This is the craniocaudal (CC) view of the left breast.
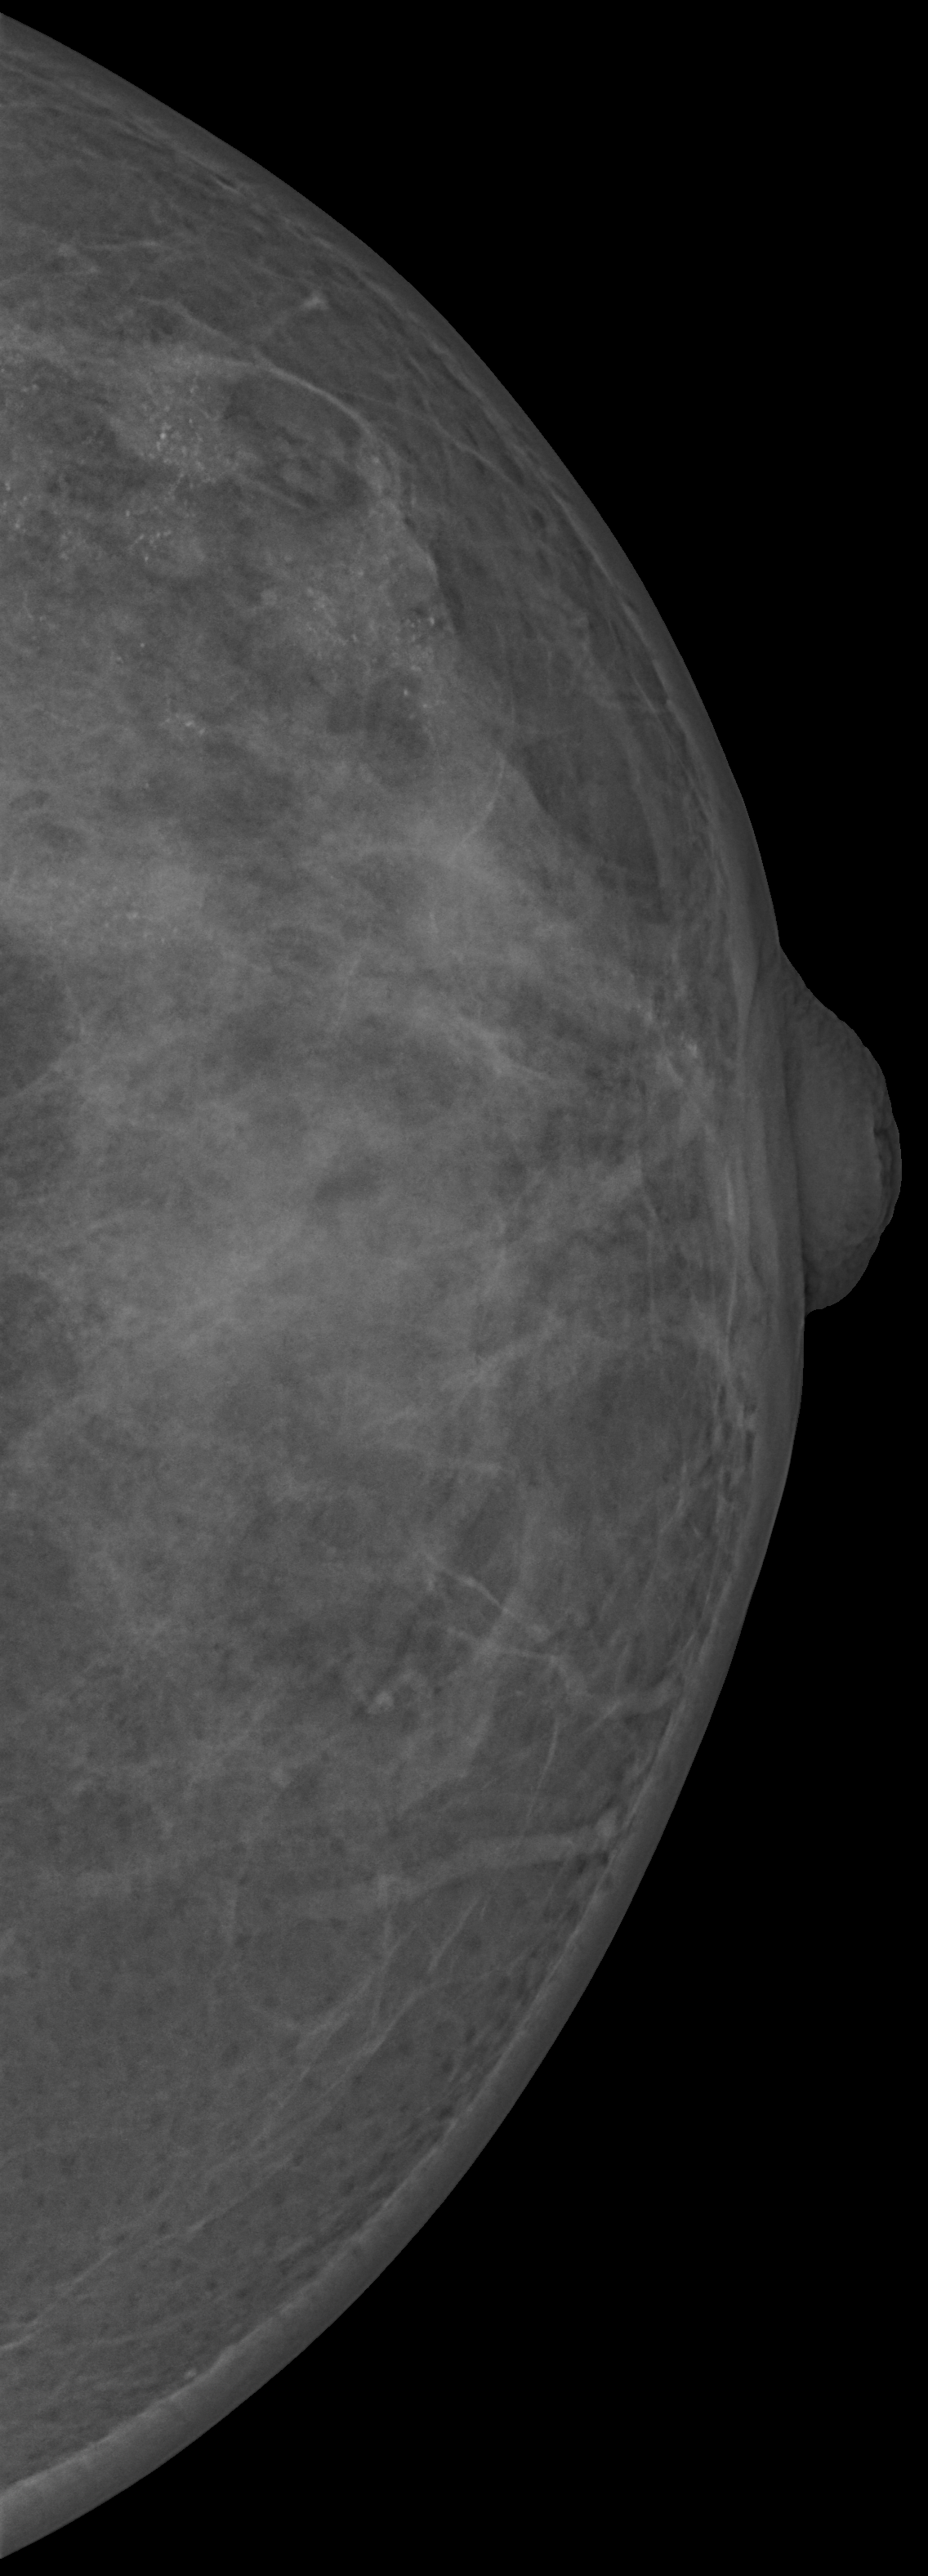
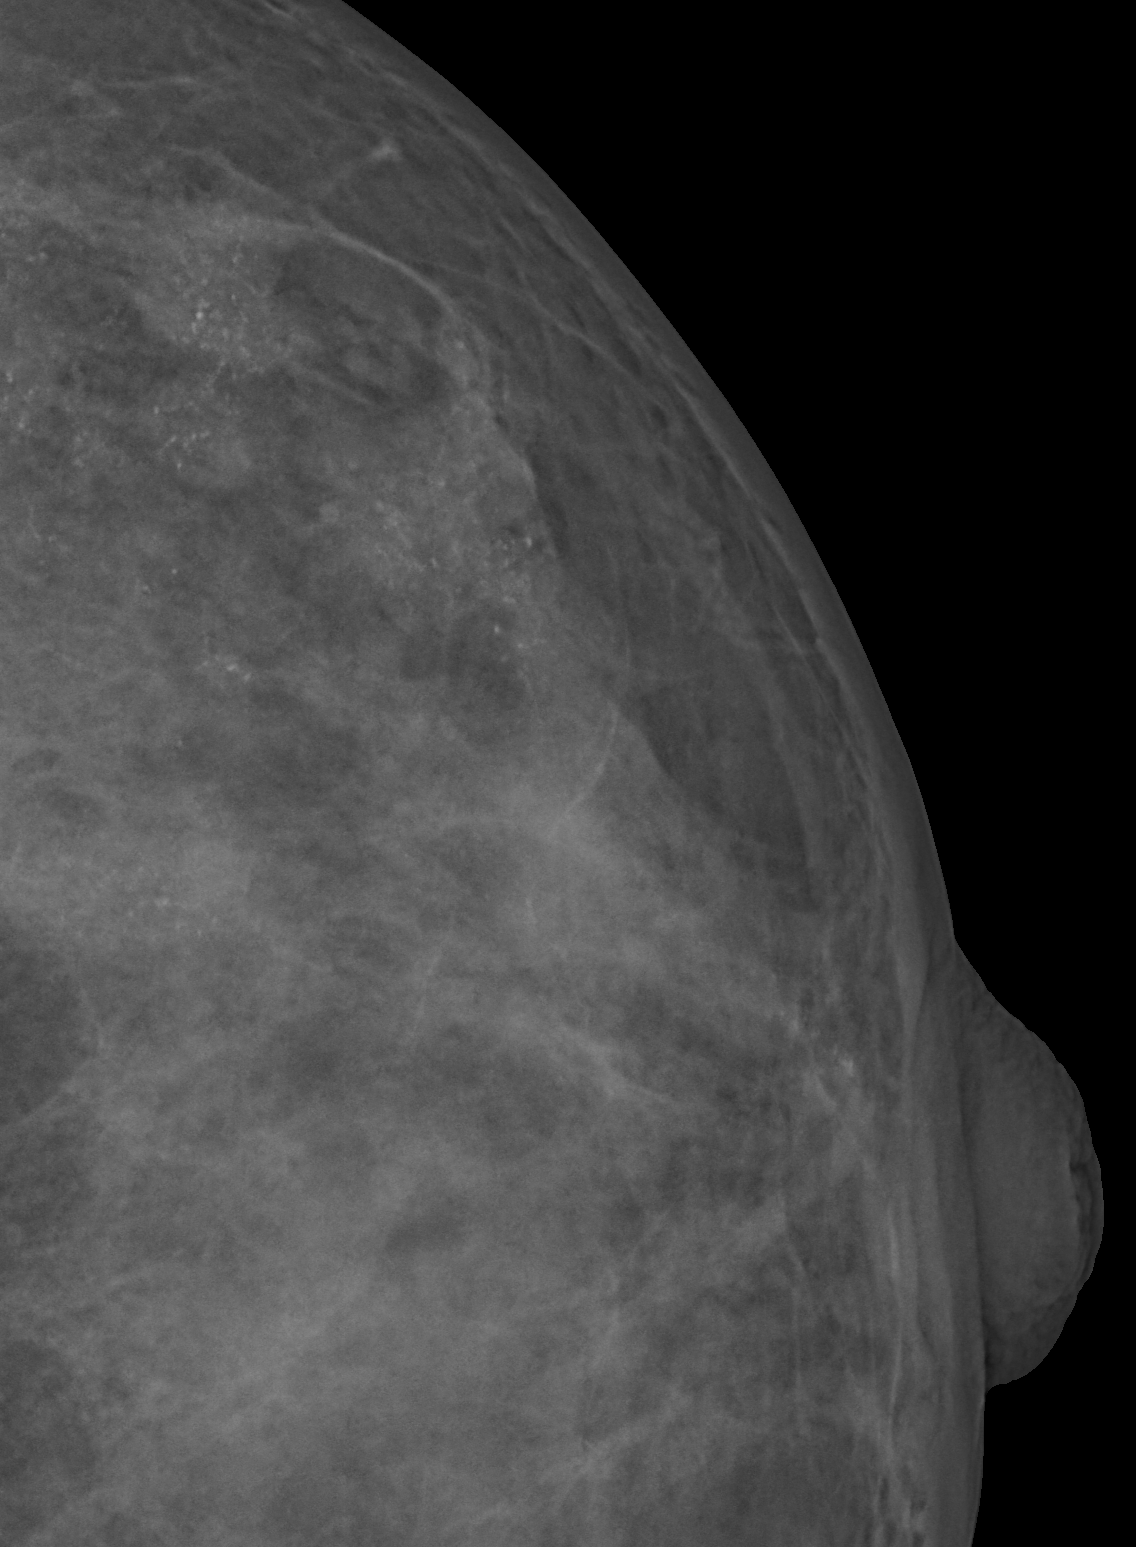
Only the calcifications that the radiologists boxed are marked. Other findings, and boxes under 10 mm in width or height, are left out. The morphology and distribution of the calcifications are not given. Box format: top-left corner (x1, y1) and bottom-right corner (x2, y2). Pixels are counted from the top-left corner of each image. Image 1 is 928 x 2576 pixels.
The radiologists marked calcifications in image 1: (x1=8, y1=310, x2=717, y2=1102).
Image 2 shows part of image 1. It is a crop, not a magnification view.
The marked calcifications lie within (x1=10, y1=161, x2=878, y2=1131) in image 2.